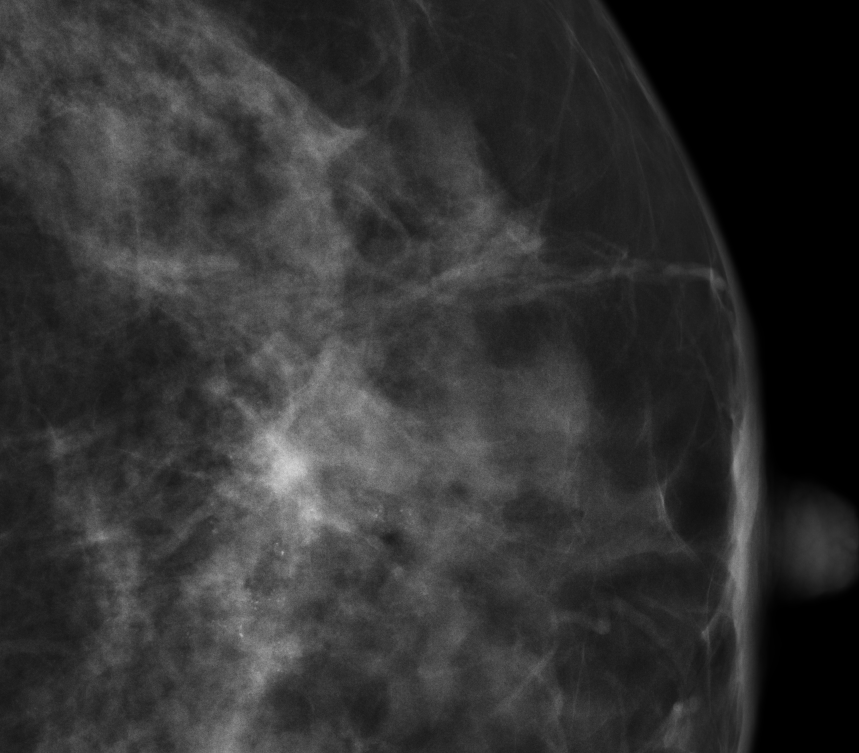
This image is cropped from a mammogram.
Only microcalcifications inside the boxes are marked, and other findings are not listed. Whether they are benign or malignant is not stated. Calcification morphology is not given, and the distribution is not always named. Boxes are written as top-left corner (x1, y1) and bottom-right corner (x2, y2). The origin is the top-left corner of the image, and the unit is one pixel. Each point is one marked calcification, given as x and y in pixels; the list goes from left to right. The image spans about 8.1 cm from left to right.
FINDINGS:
In the image, one box marks microcalcifications, at {"x1": 173, "y1": 426, "x2": 433, "y2": 677}.
The box measures about 24 x 24 mm (width x height).
16 individual microcalcifications are marked: {"x": 214, "y": 531}, {"x": 231, "y": 456}, {"x": 240, "y": 626}, {"x": 241, "y": 635}, {"x": 255, "y": 608}, {"x": 257, "y": 602}, {"x": 269, "y": 599}, {"x": 274, "y": 590}, {"x": 277, "y": 543}, {"x": 278, "y": 601}, {"x": 278, "y": 669}, {"x": 282, "y": 552}, {"x": 376, "y": 515}, {"x": 380, "y": 510}, {"x": 401, "y": 510}, {"x": 410, "y": 513}.